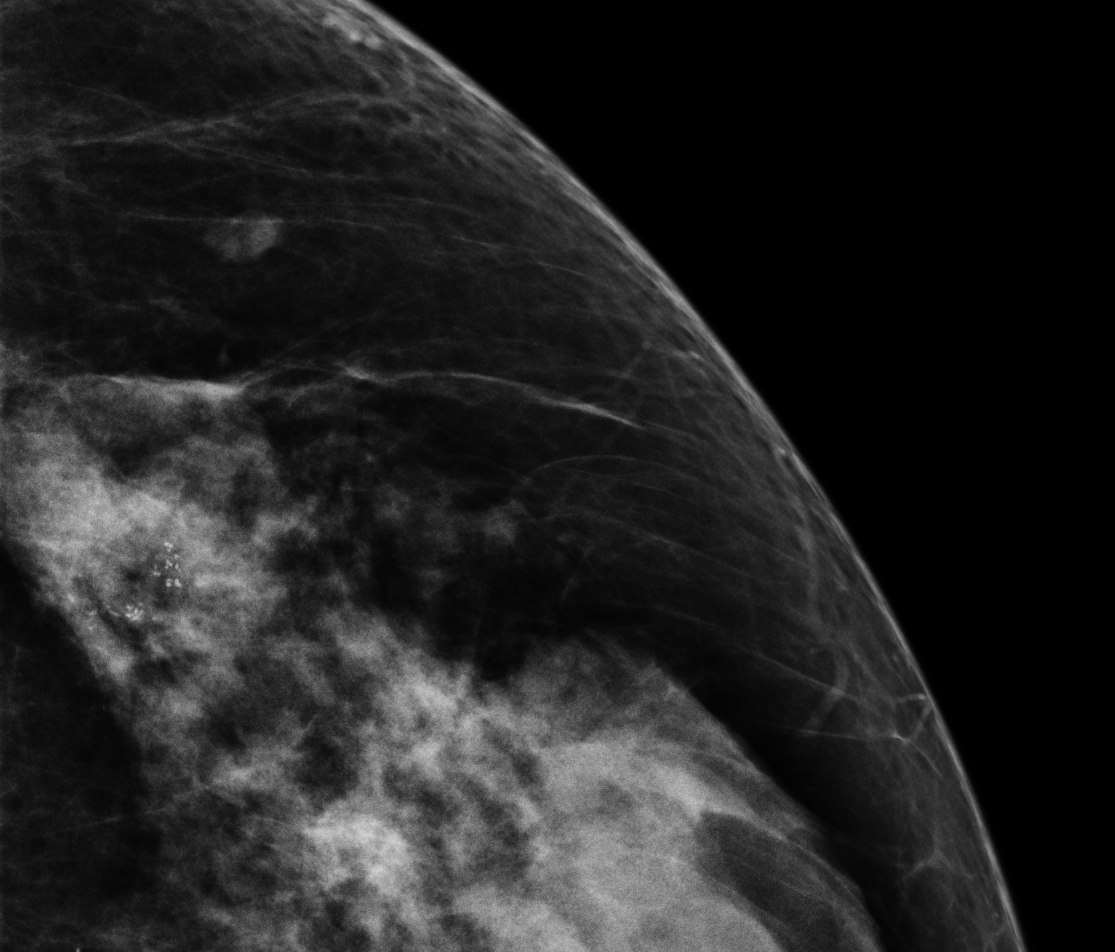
Cropped detail of a digital mammogram.
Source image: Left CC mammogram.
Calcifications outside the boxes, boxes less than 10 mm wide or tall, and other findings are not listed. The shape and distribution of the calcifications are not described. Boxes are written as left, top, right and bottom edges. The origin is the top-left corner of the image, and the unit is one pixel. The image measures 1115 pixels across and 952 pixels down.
{"finding": "microcalcifications", "boxes": [{"left": 1, "top": 314, "right": 266, "bottom": 664}]}